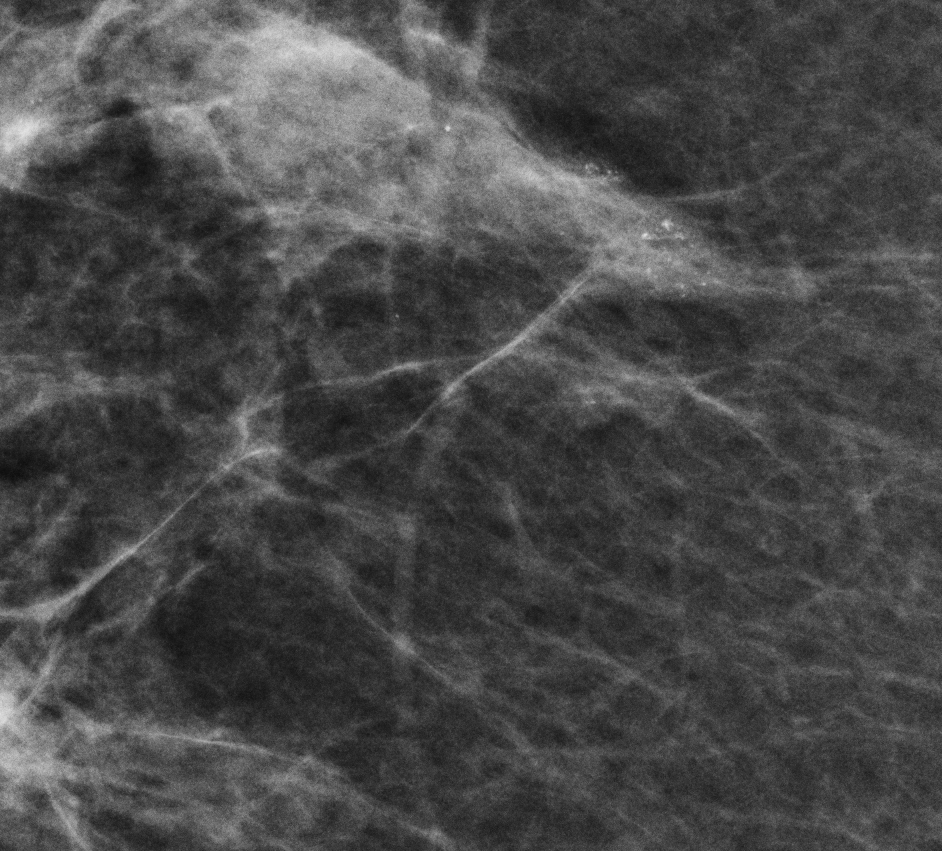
Part of a mammogram, cropped from the full view.
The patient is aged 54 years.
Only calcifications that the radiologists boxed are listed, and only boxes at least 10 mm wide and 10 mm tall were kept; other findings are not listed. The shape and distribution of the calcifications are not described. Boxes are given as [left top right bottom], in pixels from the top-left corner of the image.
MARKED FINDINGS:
The radiologists marked microcalcifications: [514 135 805 331].